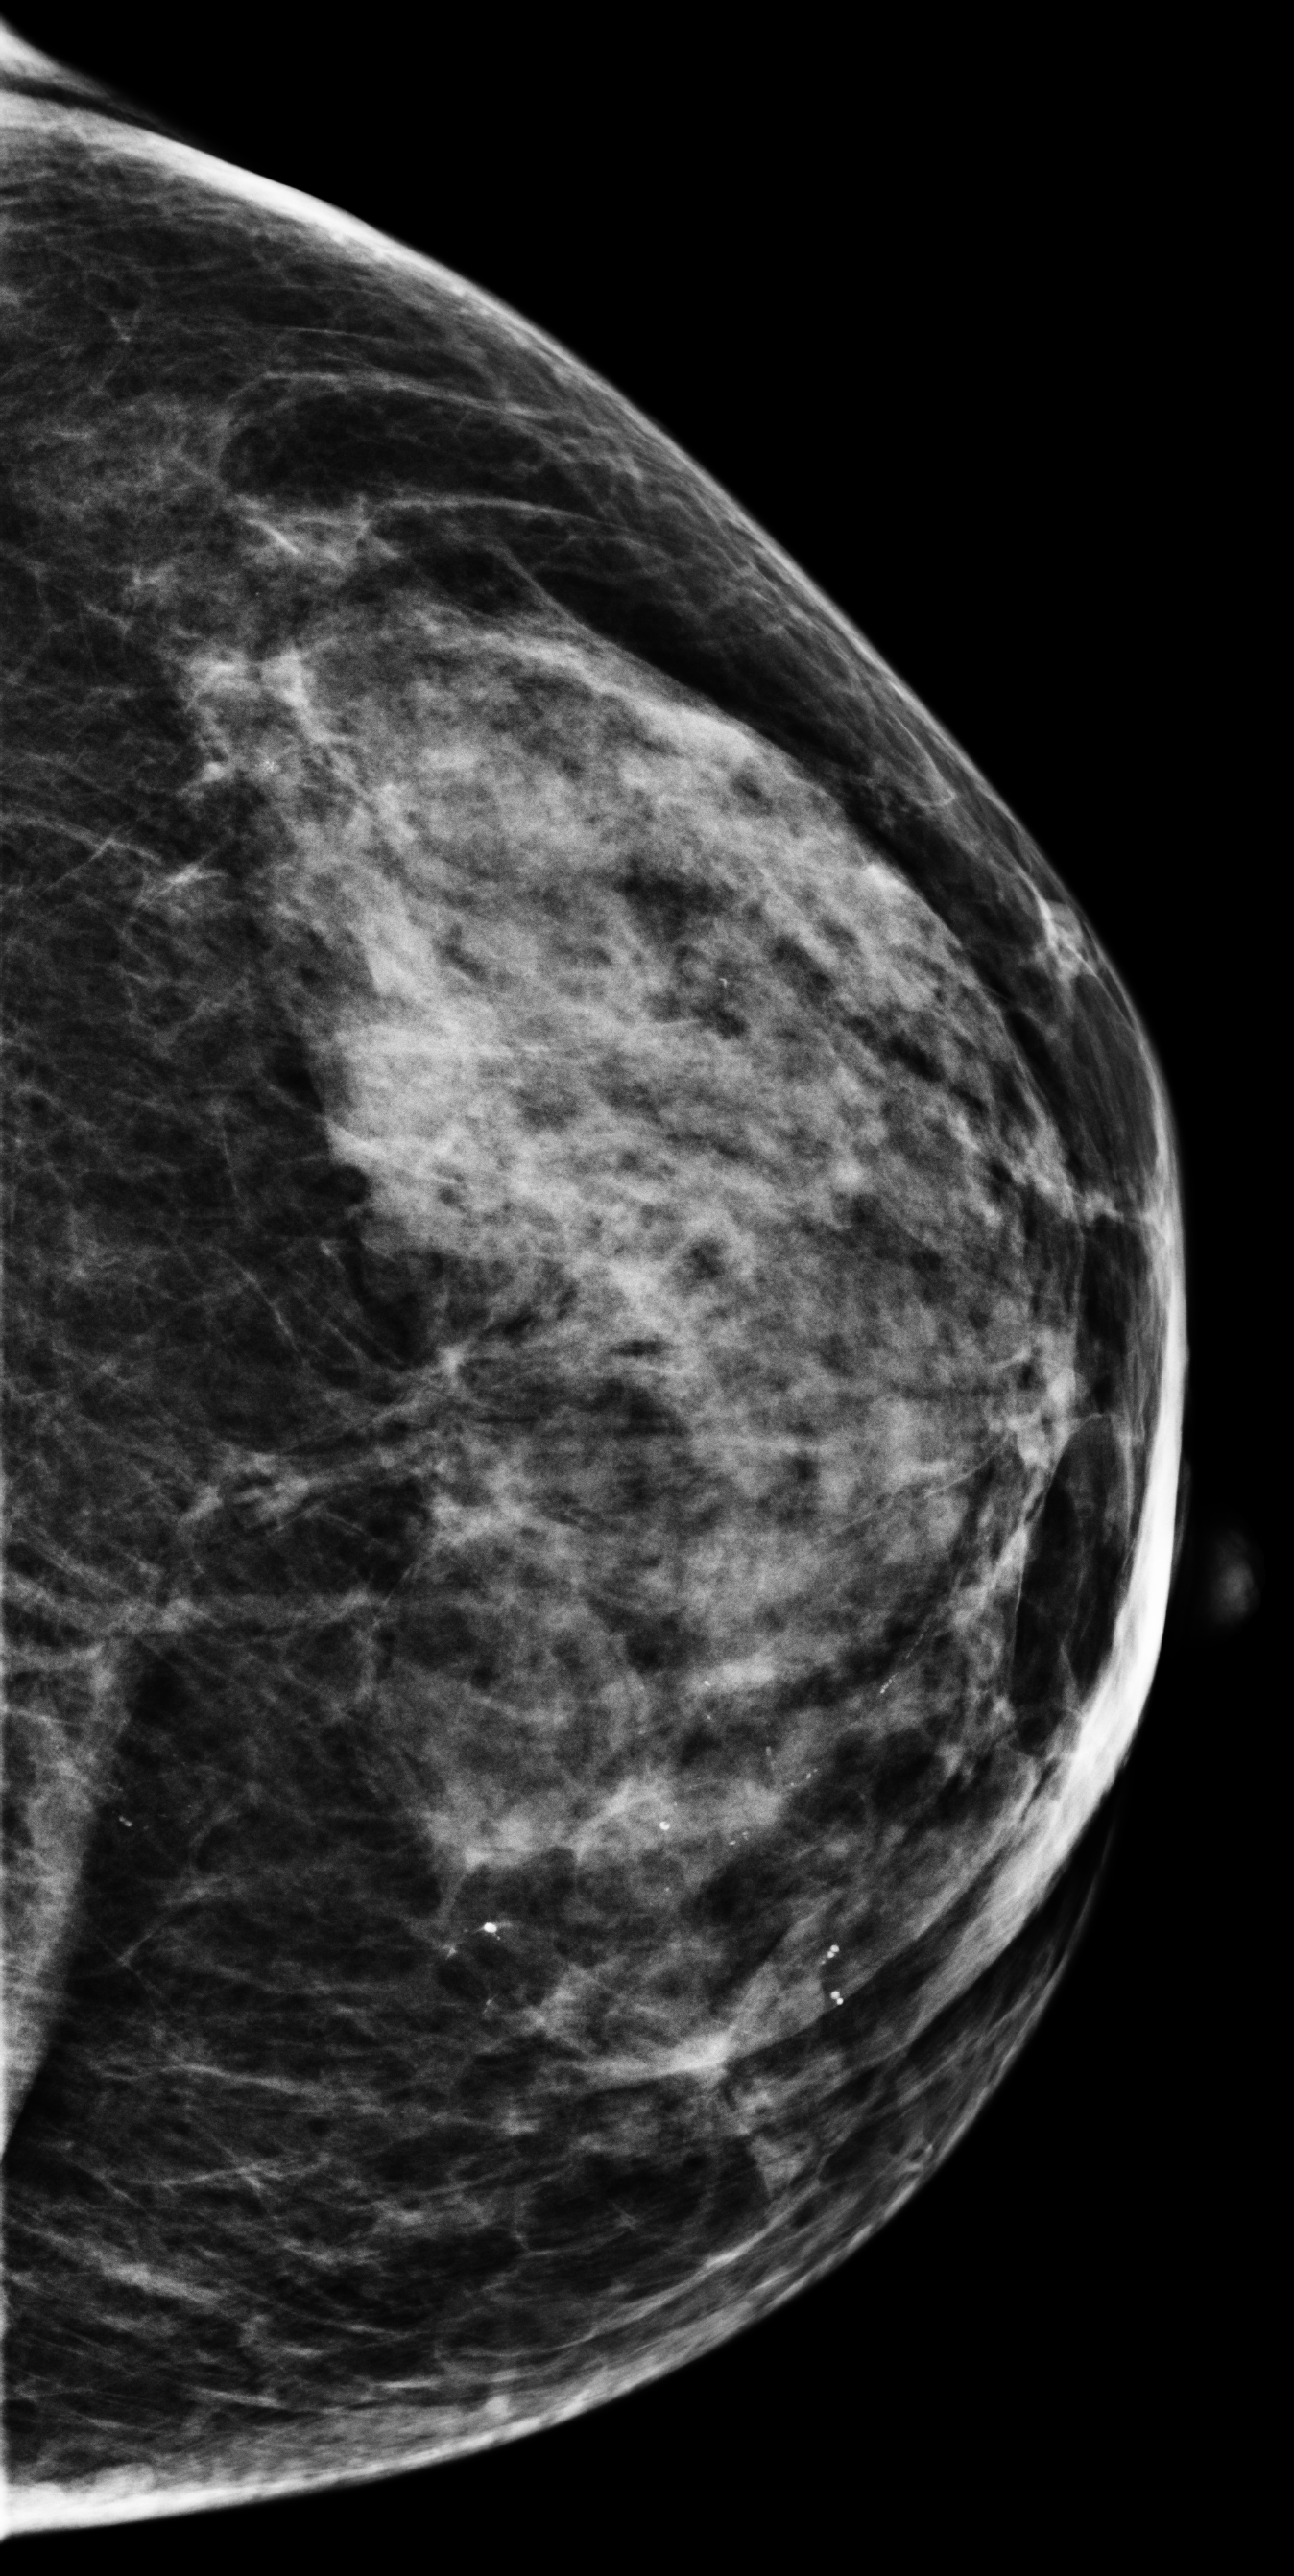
Examination: mammography. Left breast, CC view.
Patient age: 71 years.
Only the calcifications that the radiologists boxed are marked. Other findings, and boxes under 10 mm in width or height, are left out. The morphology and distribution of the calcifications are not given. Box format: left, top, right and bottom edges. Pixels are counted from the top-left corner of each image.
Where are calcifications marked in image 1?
Microcalcifications are marked in image 1 (two boxes): {"left": 35, "top": 1703, "right": 269, "bottom": 1878} and {"left": 639, "top": 1602, "right": 943, "bottom": 1859}.
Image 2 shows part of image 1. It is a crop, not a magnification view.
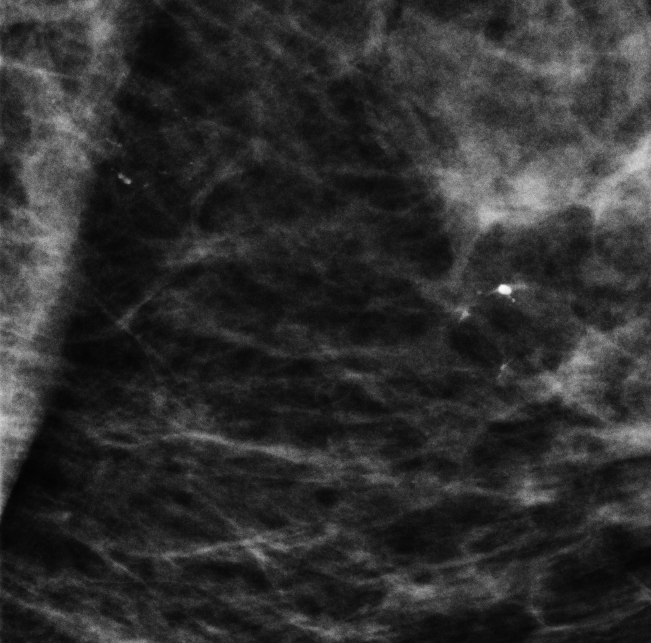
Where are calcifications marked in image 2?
Marked in image 2: microcalcifications, at {"left": 30, "top": 55, "right": 274, "bottom": 238}.
Image 2 contains the first of the boxes listed for image 1.
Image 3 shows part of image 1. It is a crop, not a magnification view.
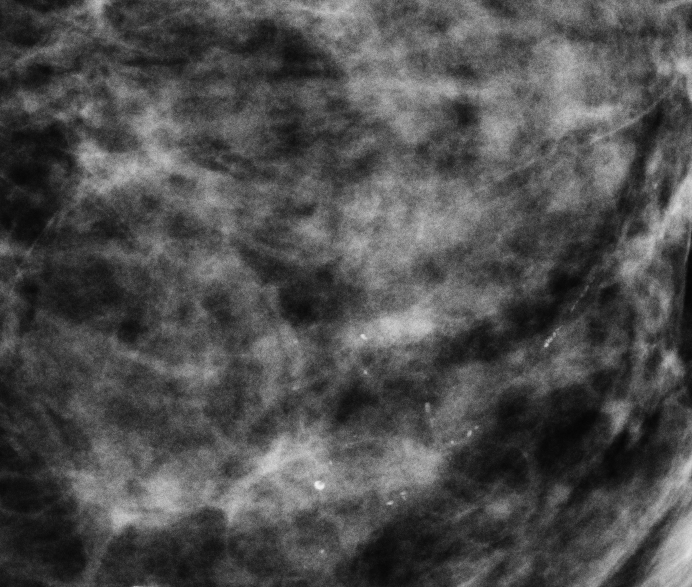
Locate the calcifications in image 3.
The marked calcifications lie within {"left": 293, "top": 252, "right": 609, "bottom": 520} in image 3.
Image 3 contains the second of the boxes listed for image 1.